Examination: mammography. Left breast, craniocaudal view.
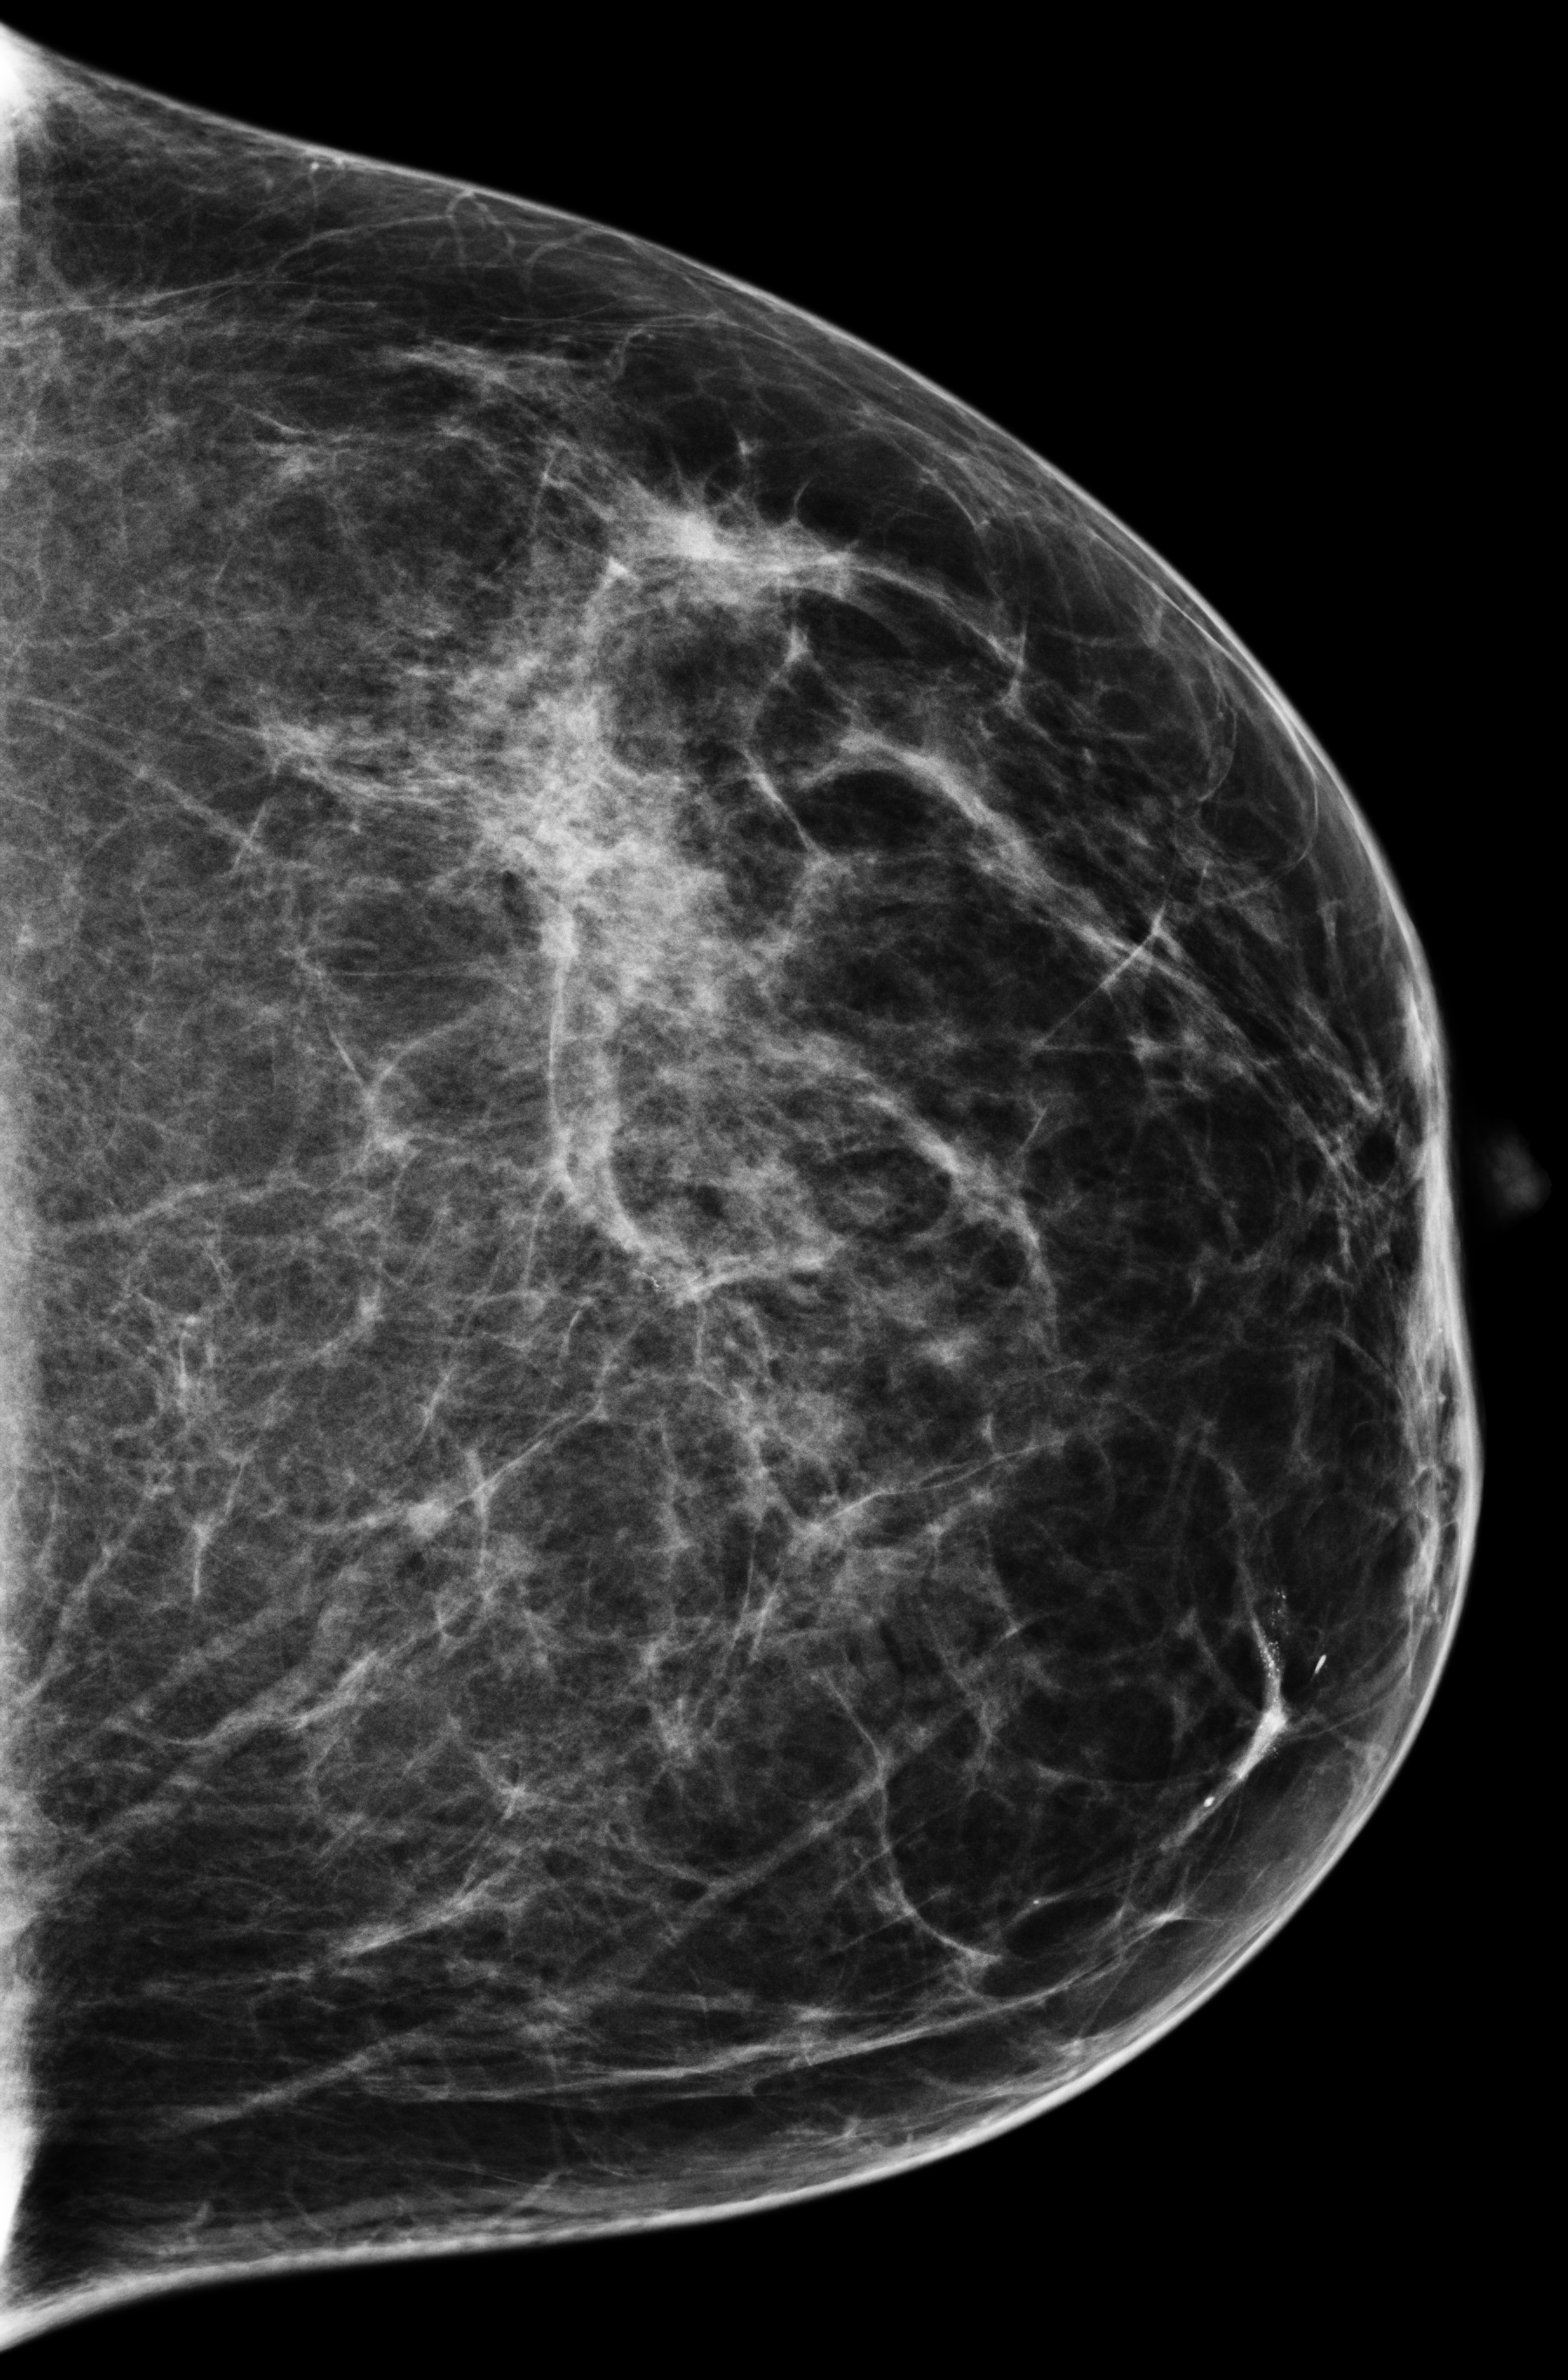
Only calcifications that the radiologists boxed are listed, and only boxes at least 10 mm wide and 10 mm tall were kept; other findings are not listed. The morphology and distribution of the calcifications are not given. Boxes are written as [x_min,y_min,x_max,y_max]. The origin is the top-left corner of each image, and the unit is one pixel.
{"image": 1, "finding": "calcifications", "boxes": [[1204,1558,1362,1767]]}
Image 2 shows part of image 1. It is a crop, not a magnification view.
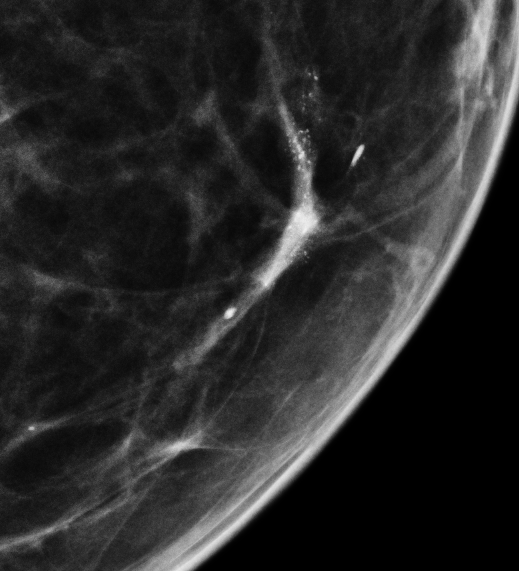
{"image": 2, "finding": "calcifications", "boxes": [[224,34,405,273]]}